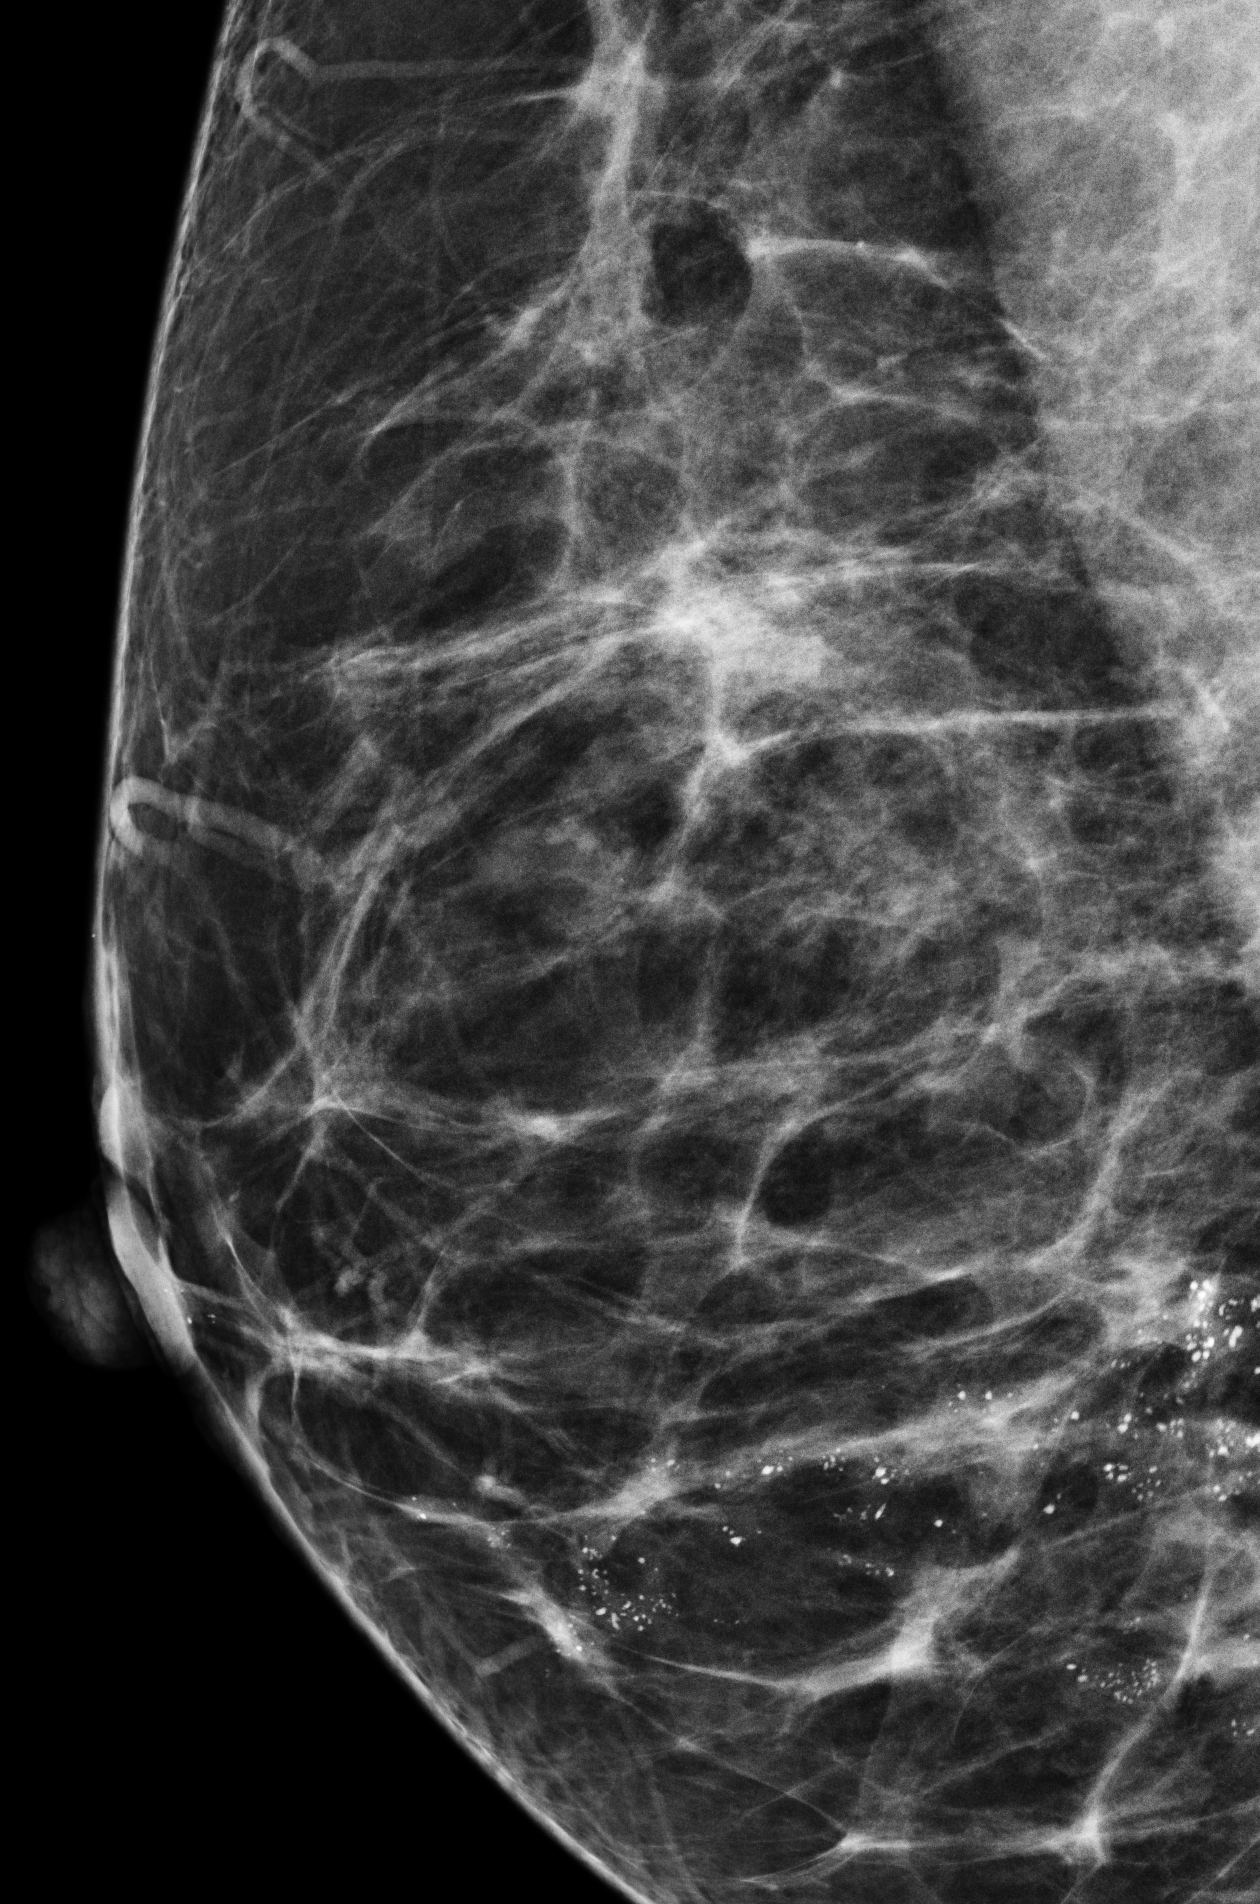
This image is cropped from a mammogram.
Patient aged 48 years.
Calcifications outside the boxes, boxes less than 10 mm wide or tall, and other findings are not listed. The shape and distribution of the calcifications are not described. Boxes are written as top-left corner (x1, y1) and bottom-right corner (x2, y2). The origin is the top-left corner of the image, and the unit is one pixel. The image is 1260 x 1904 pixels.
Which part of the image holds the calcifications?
The radiologists marked microcalcifications: (x1=510, y1=1276, x2=1260, y2=1661).